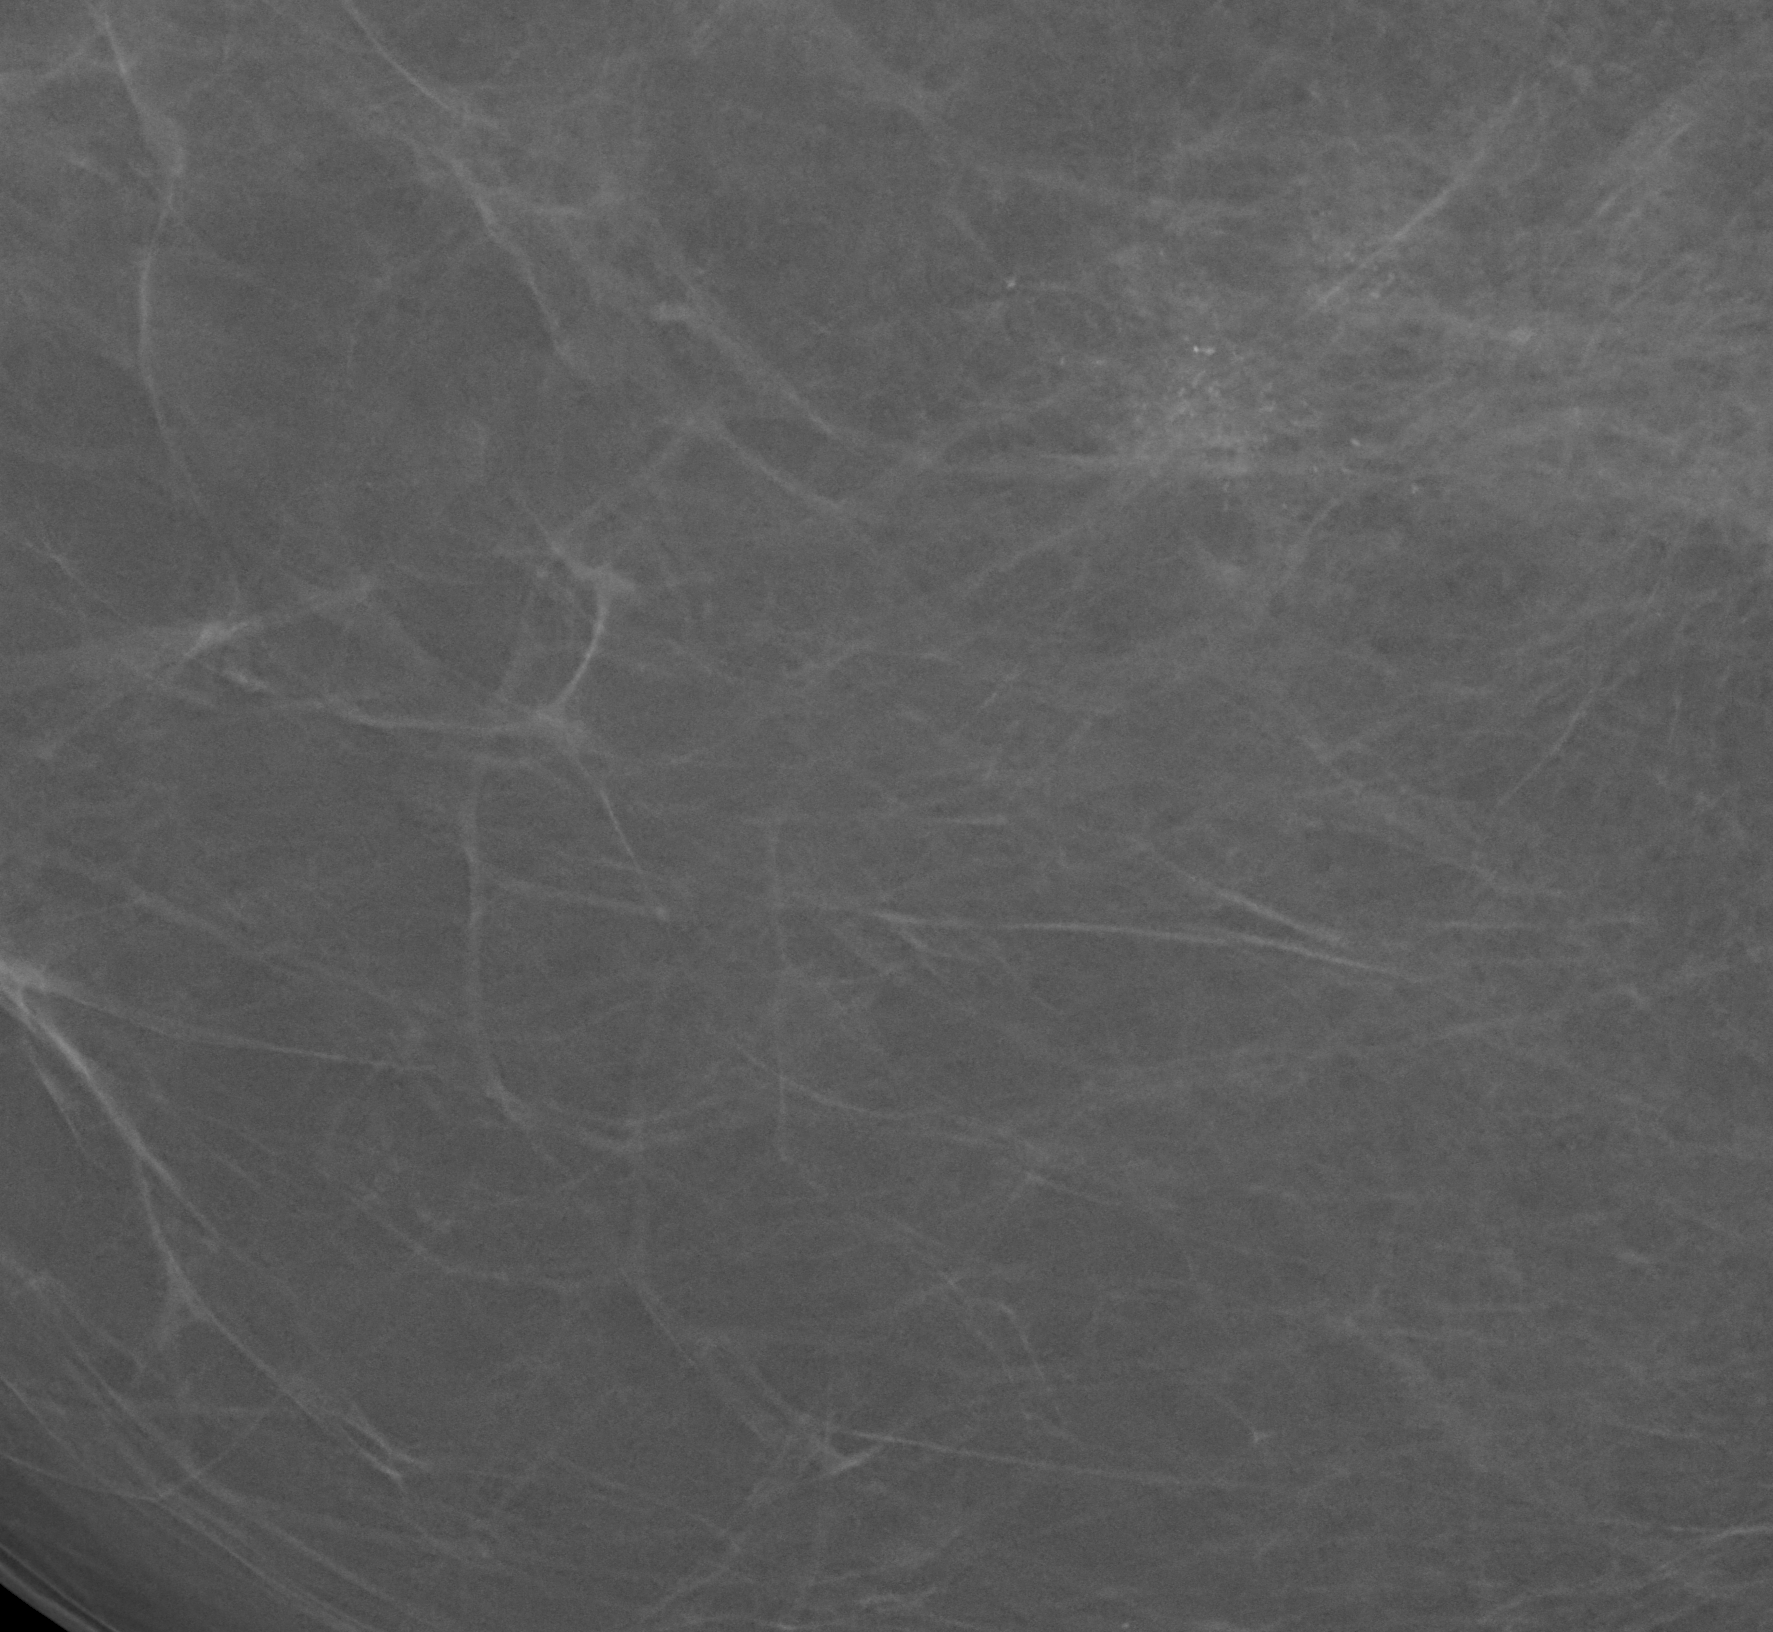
Part of a mammogram, cropped from the full view.
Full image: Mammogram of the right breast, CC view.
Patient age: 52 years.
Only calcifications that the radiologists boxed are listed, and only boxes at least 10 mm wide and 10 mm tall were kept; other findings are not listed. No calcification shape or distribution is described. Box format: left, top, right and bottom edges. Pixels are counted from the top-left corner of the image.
Marked: microcalcifications, at (left=977, top=139, right=1485, bottom=578).